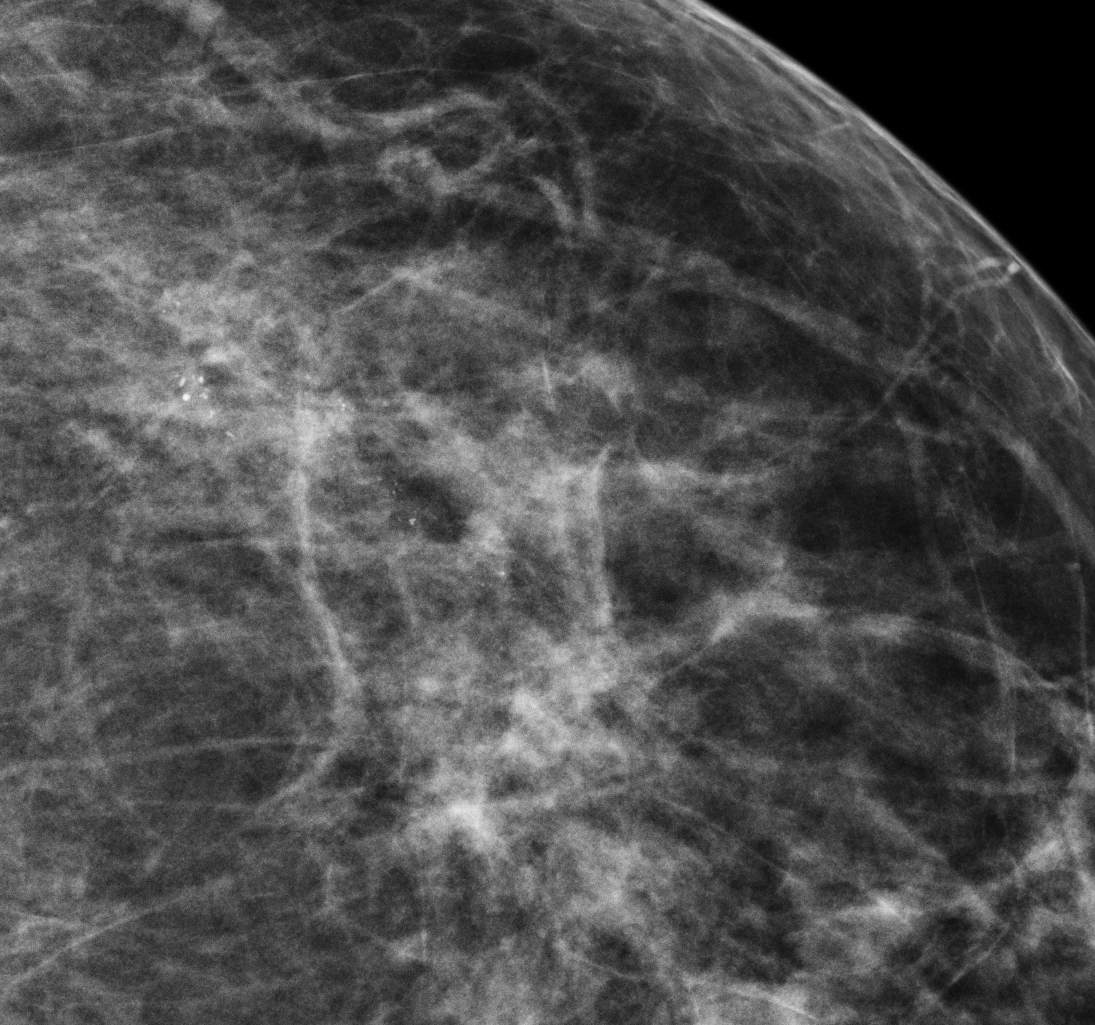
This image is cropped from a mammogram.
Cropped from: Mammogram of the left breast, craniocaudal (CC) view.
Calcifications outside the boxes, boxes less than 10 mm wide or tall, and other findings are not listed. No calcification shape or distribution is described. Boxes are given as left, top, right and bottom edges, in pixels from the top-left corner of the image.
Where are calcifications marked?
Calcifications are marked (one box): (left=130, top=283, right=401, bottom=476).